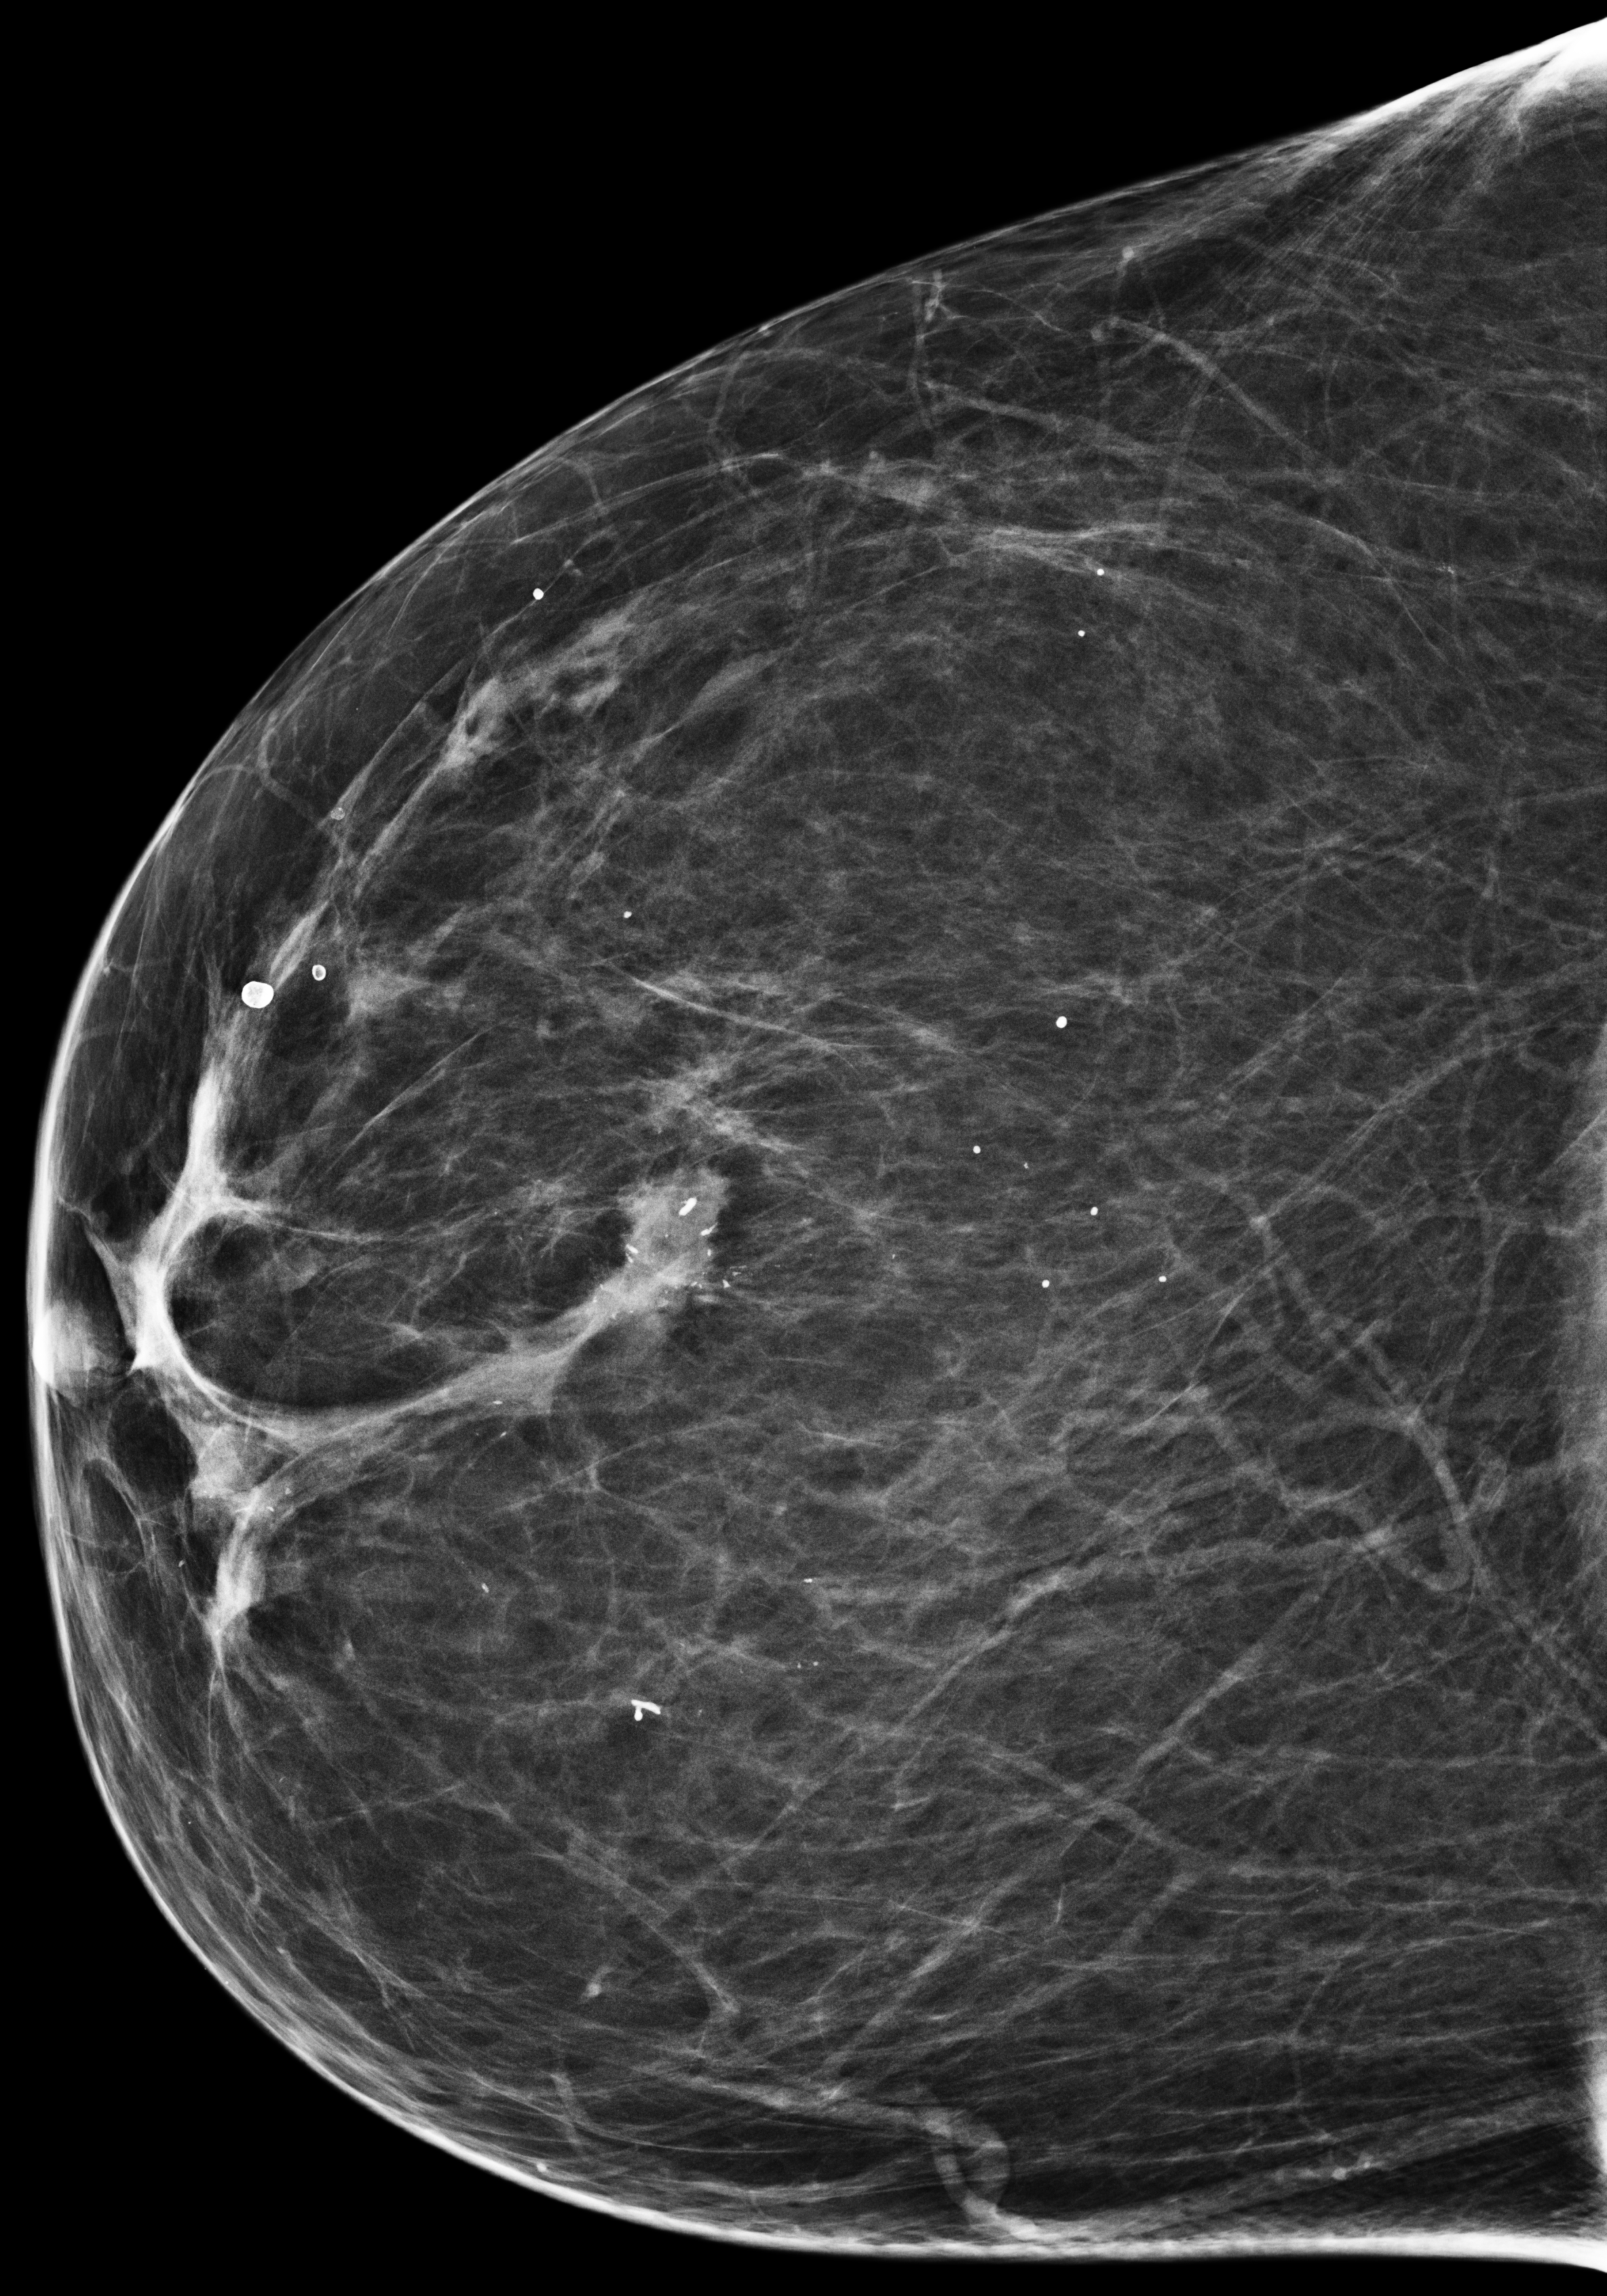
Mammogram of the right breast, craniocaudal (CC) view.
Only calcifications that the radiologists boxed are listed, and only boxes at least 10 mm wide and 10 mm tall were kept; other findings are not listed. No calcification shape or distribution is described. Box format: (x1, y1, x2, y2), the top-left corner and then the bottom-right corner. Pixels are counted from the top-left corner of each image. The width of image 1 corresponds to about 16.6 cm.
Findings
Calcifications are marked in image 1 (one box): (195, 1142, 785, 1546).
The box measures about 61 x 42 mm (width x height).
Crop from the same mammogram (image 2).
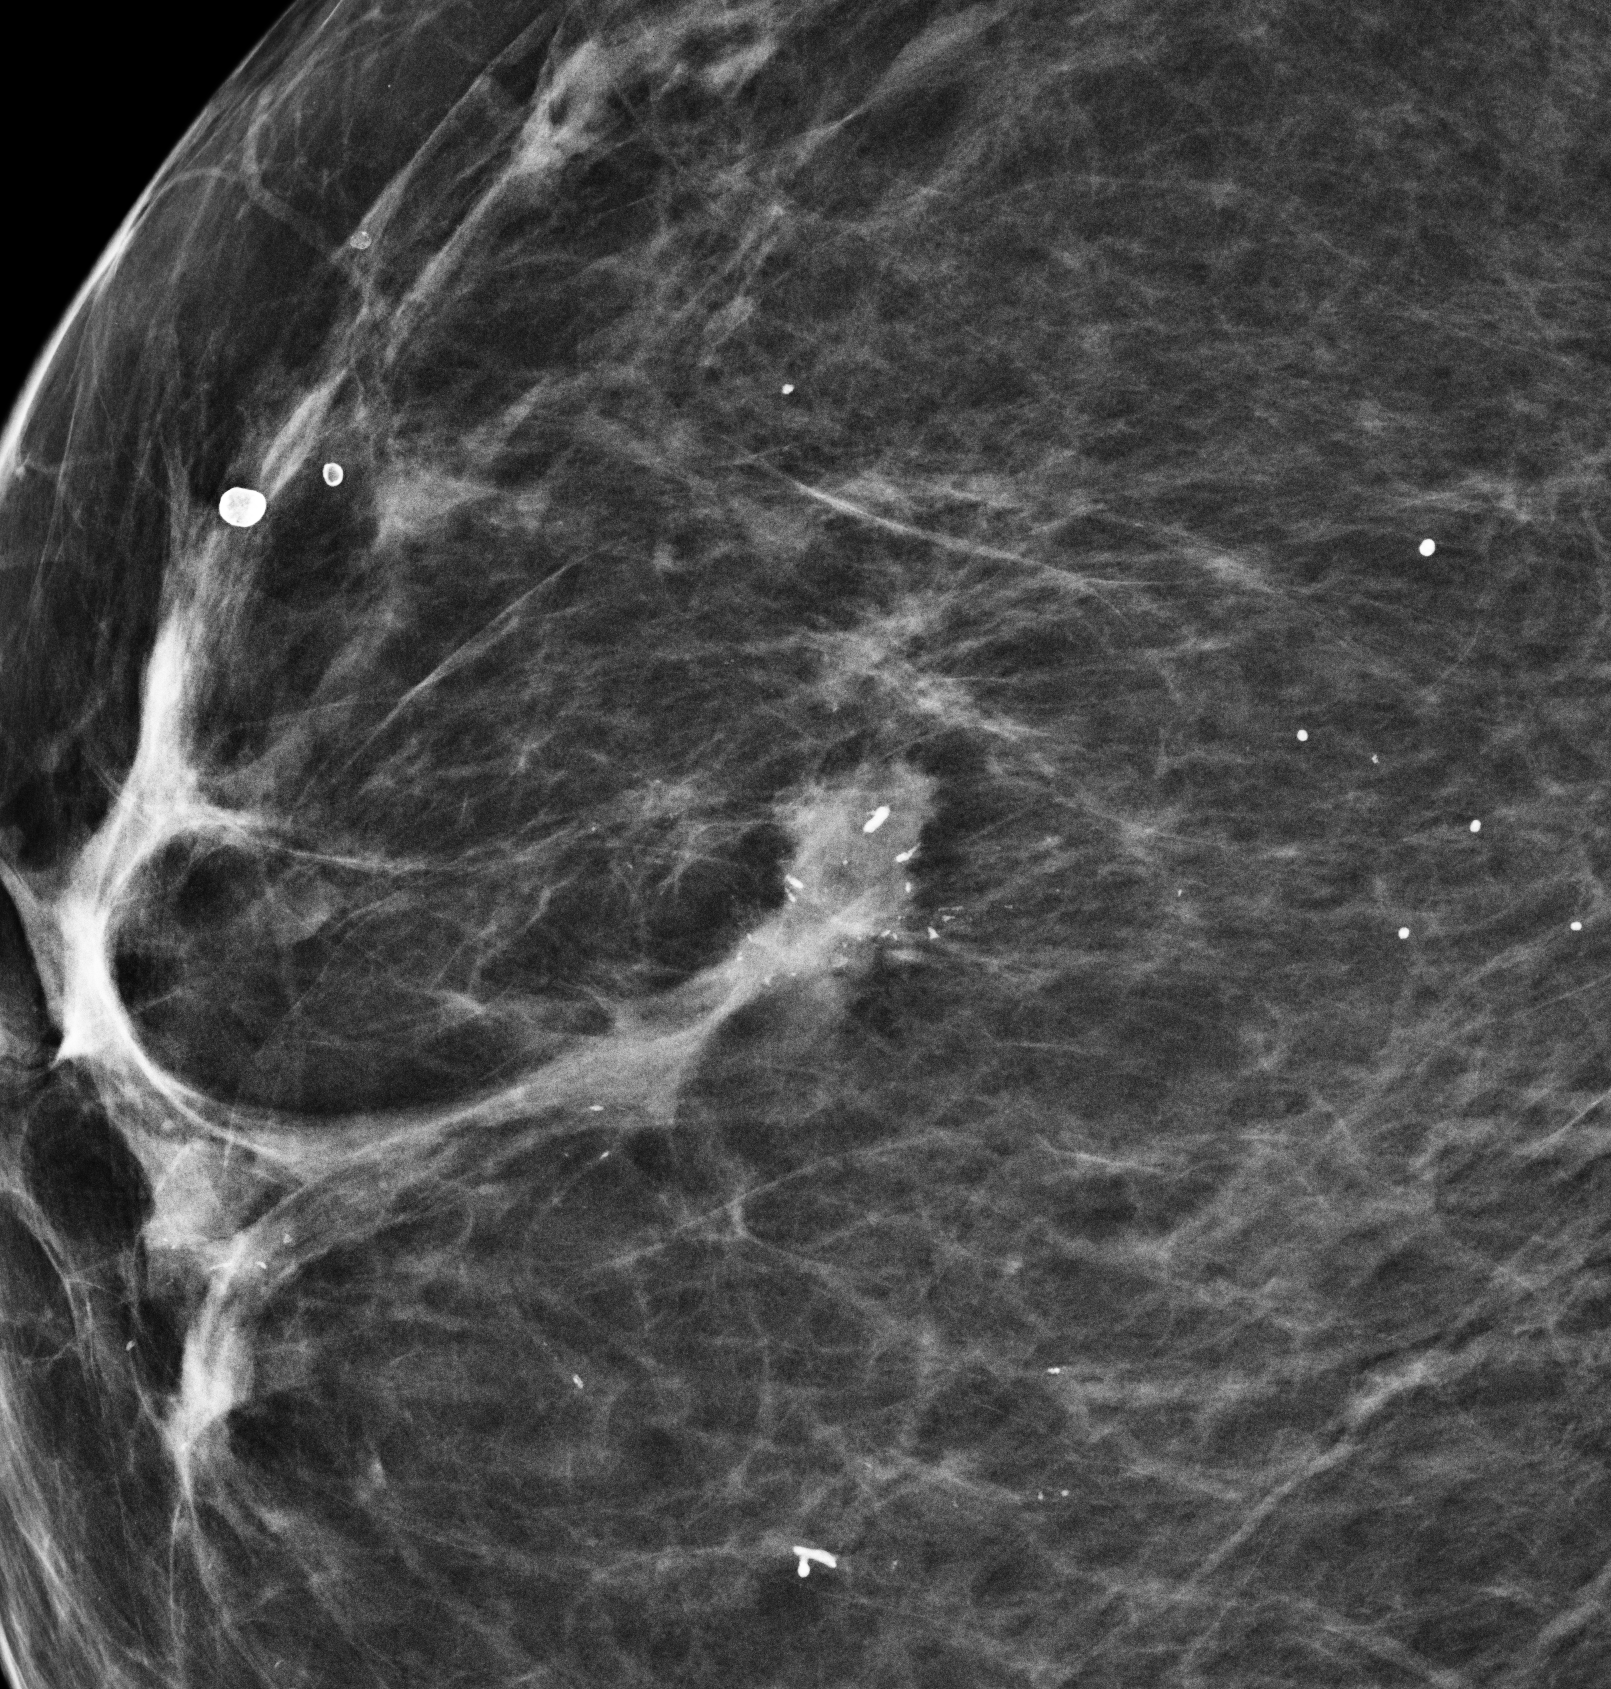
Calcifications are marked in image 2 (one box): (150, 724, 1020, 1319).